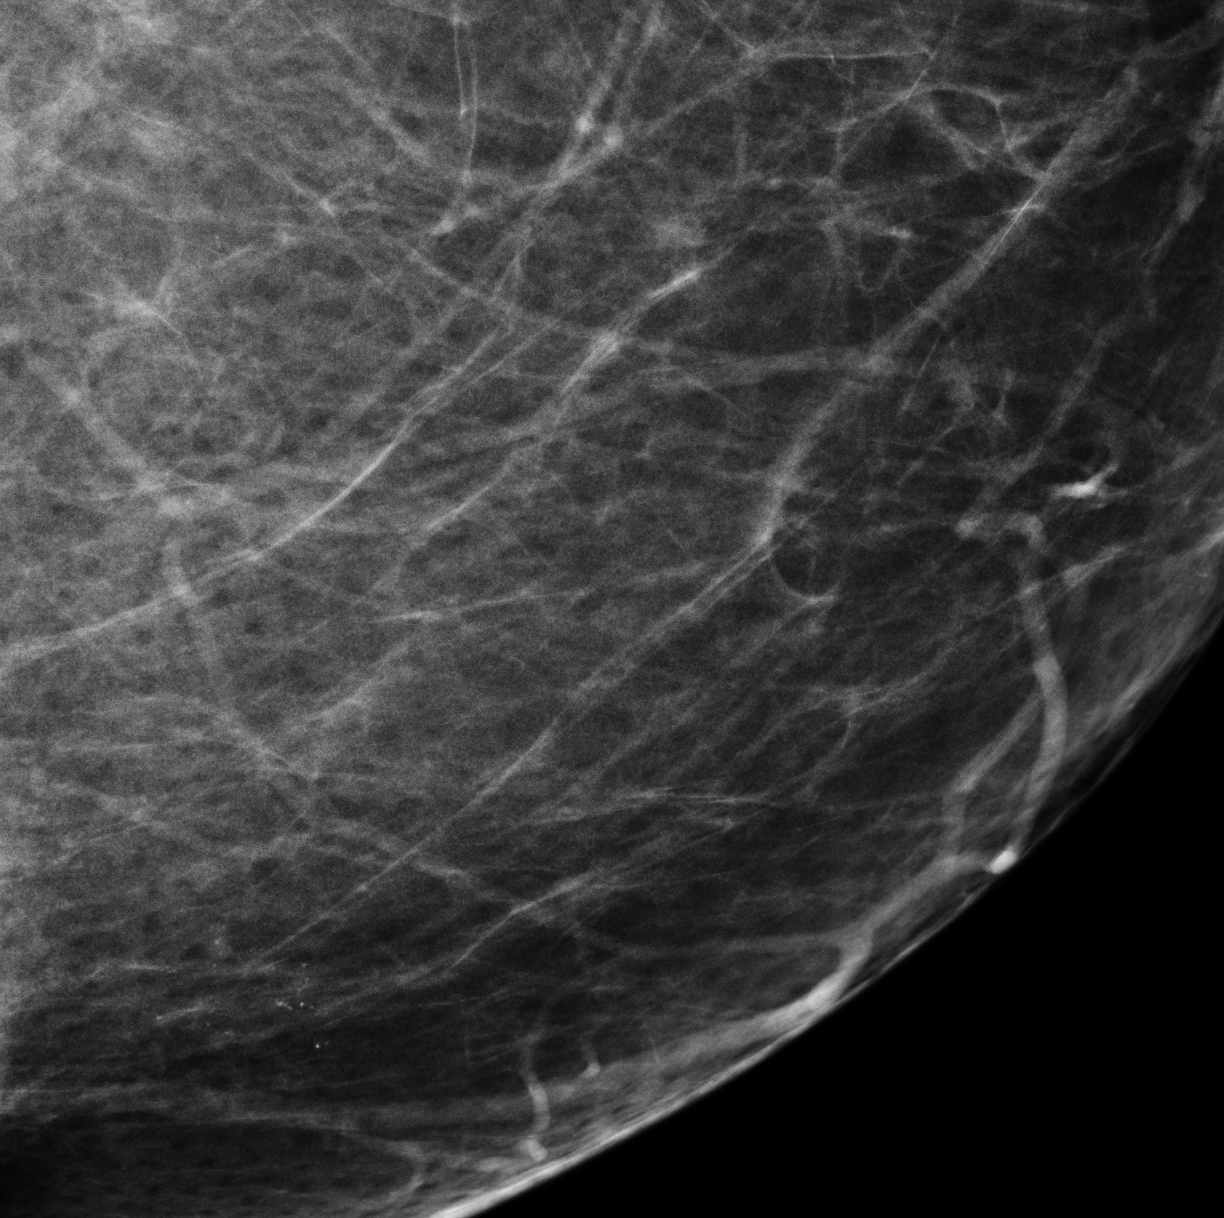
This image is cropped from a mammogram.
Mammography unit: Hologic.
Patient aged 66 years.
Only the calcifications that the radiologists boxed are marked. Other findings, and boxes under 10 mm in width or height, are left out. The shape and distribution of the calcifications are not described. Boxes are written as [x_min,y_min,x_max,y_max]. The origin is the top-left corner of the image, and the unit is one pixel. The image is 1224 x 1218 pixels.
{"finding": "calcifications", "boxes": [[111,781,391,1090]]}